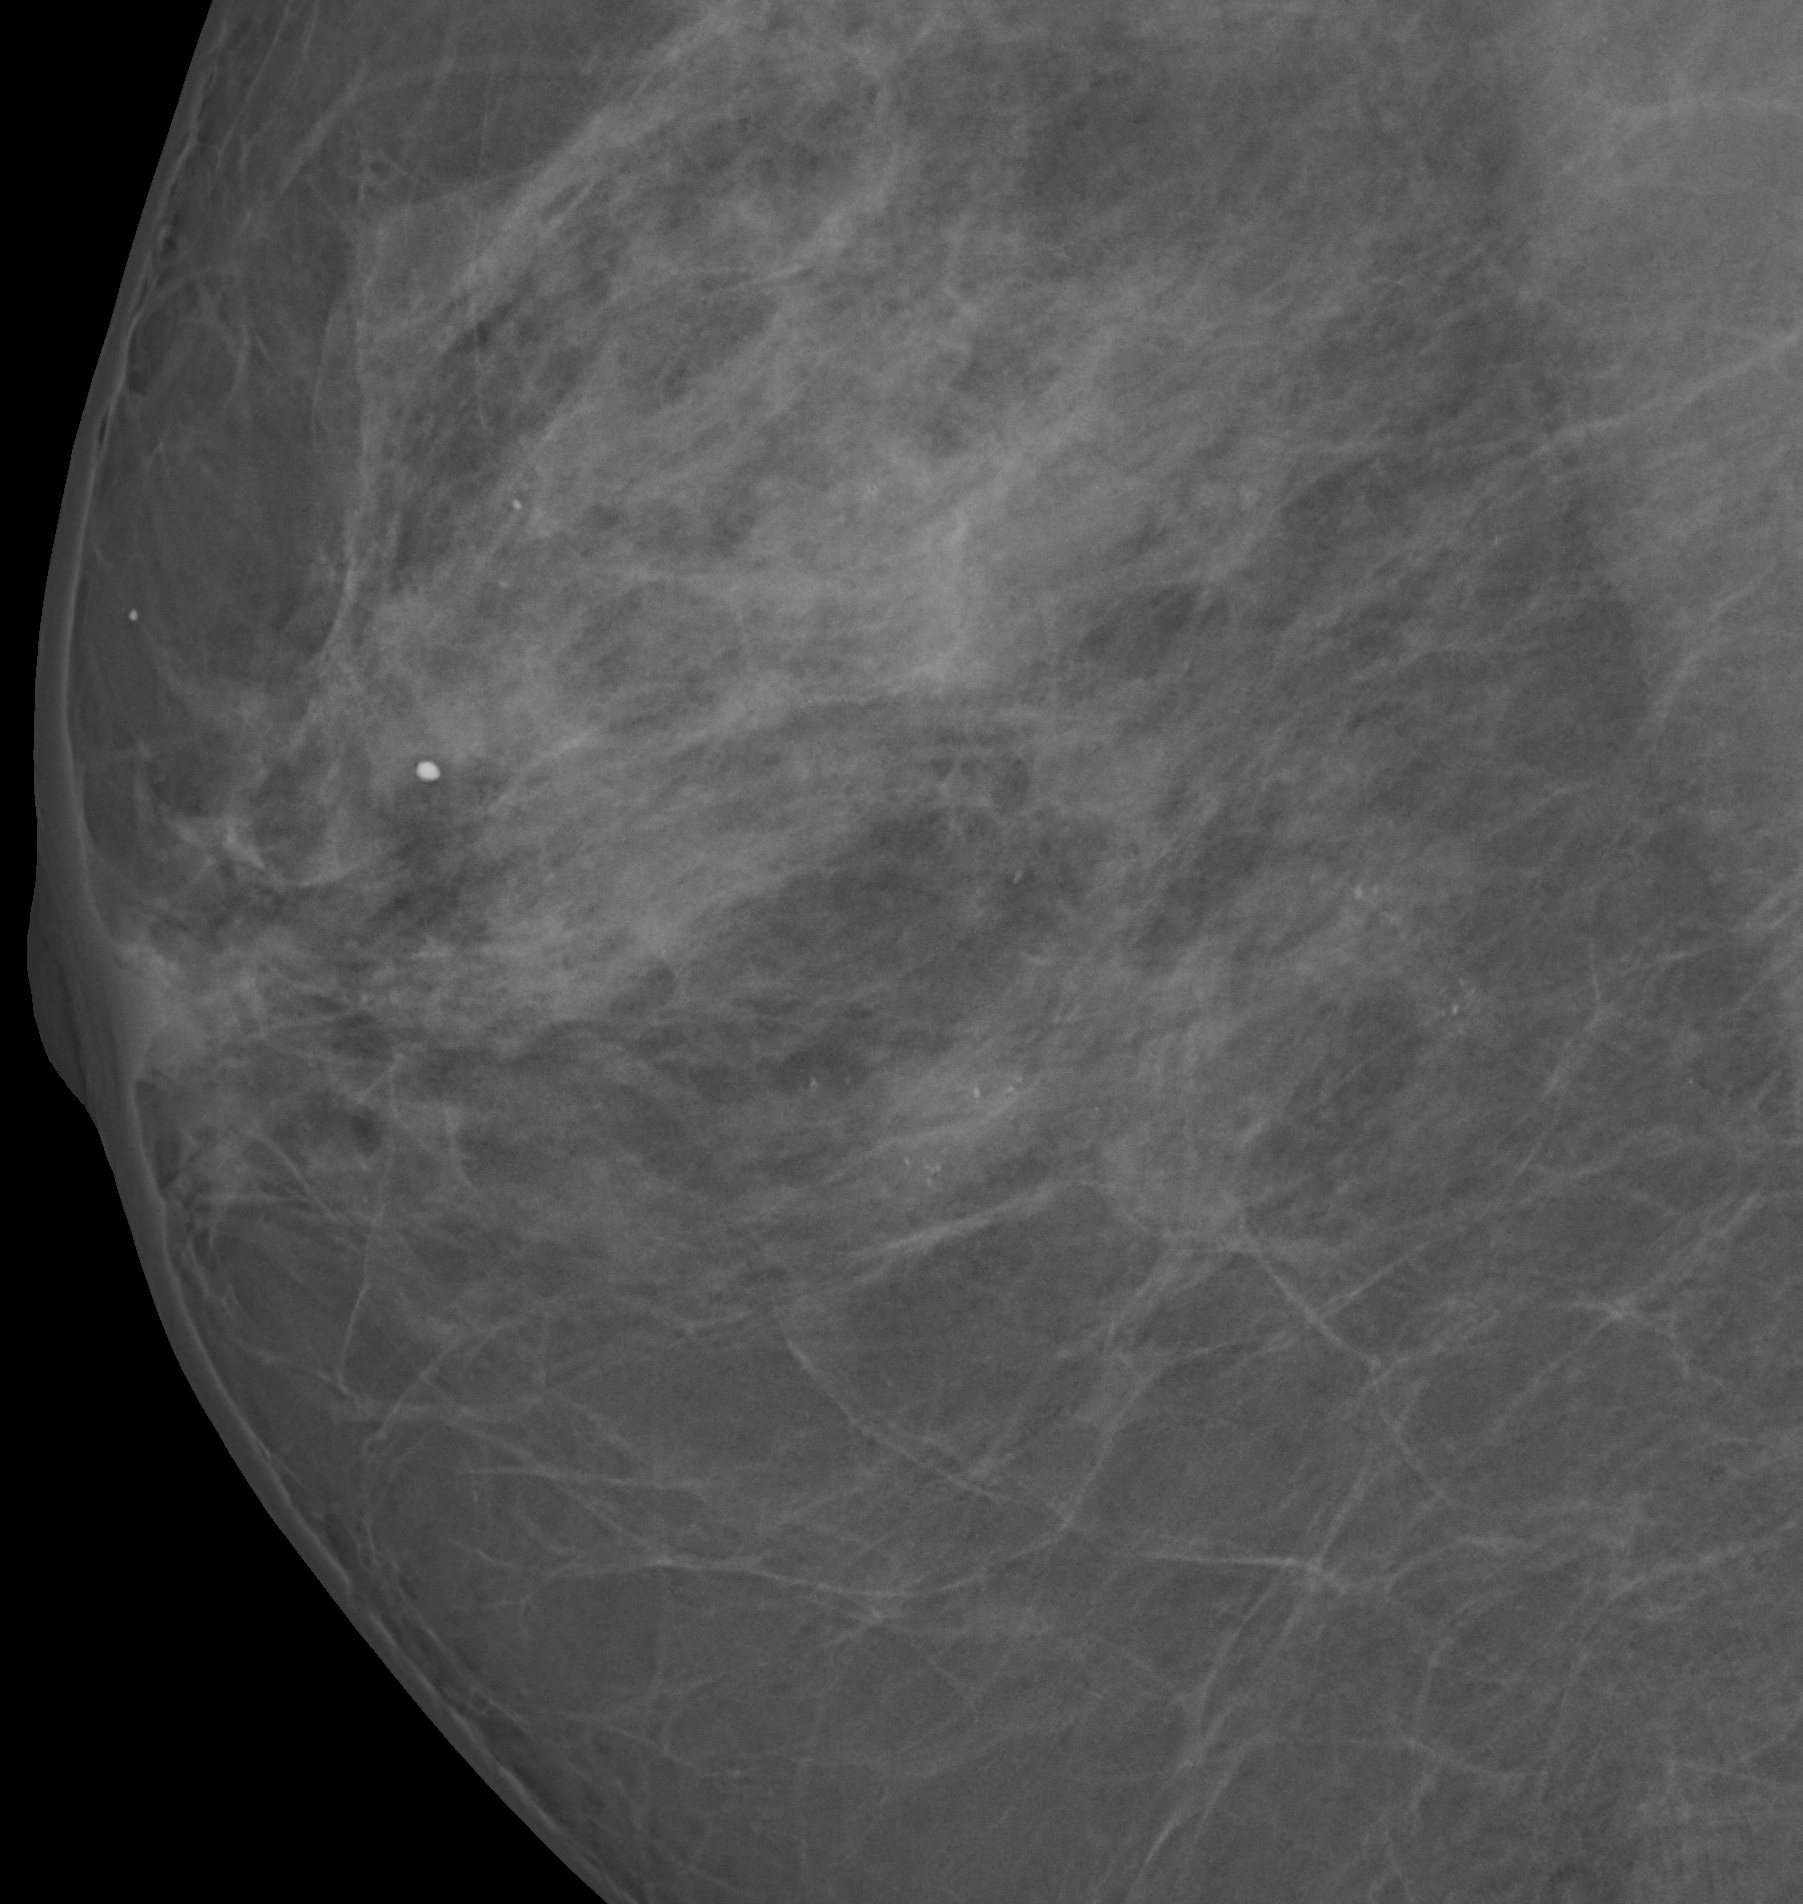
This image is cropped from a mammogram.
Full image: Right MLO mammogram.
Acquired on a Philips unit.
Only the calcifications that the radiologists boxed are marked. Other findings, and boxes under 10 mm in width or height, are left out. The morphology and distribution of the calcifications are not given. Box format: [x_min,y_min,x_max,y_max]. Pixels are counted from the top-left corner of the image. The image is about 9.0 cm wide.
The radiologists marked calcifications: [867,872,1501,1213].
The box measures about 32 x 17 mm (width x height).